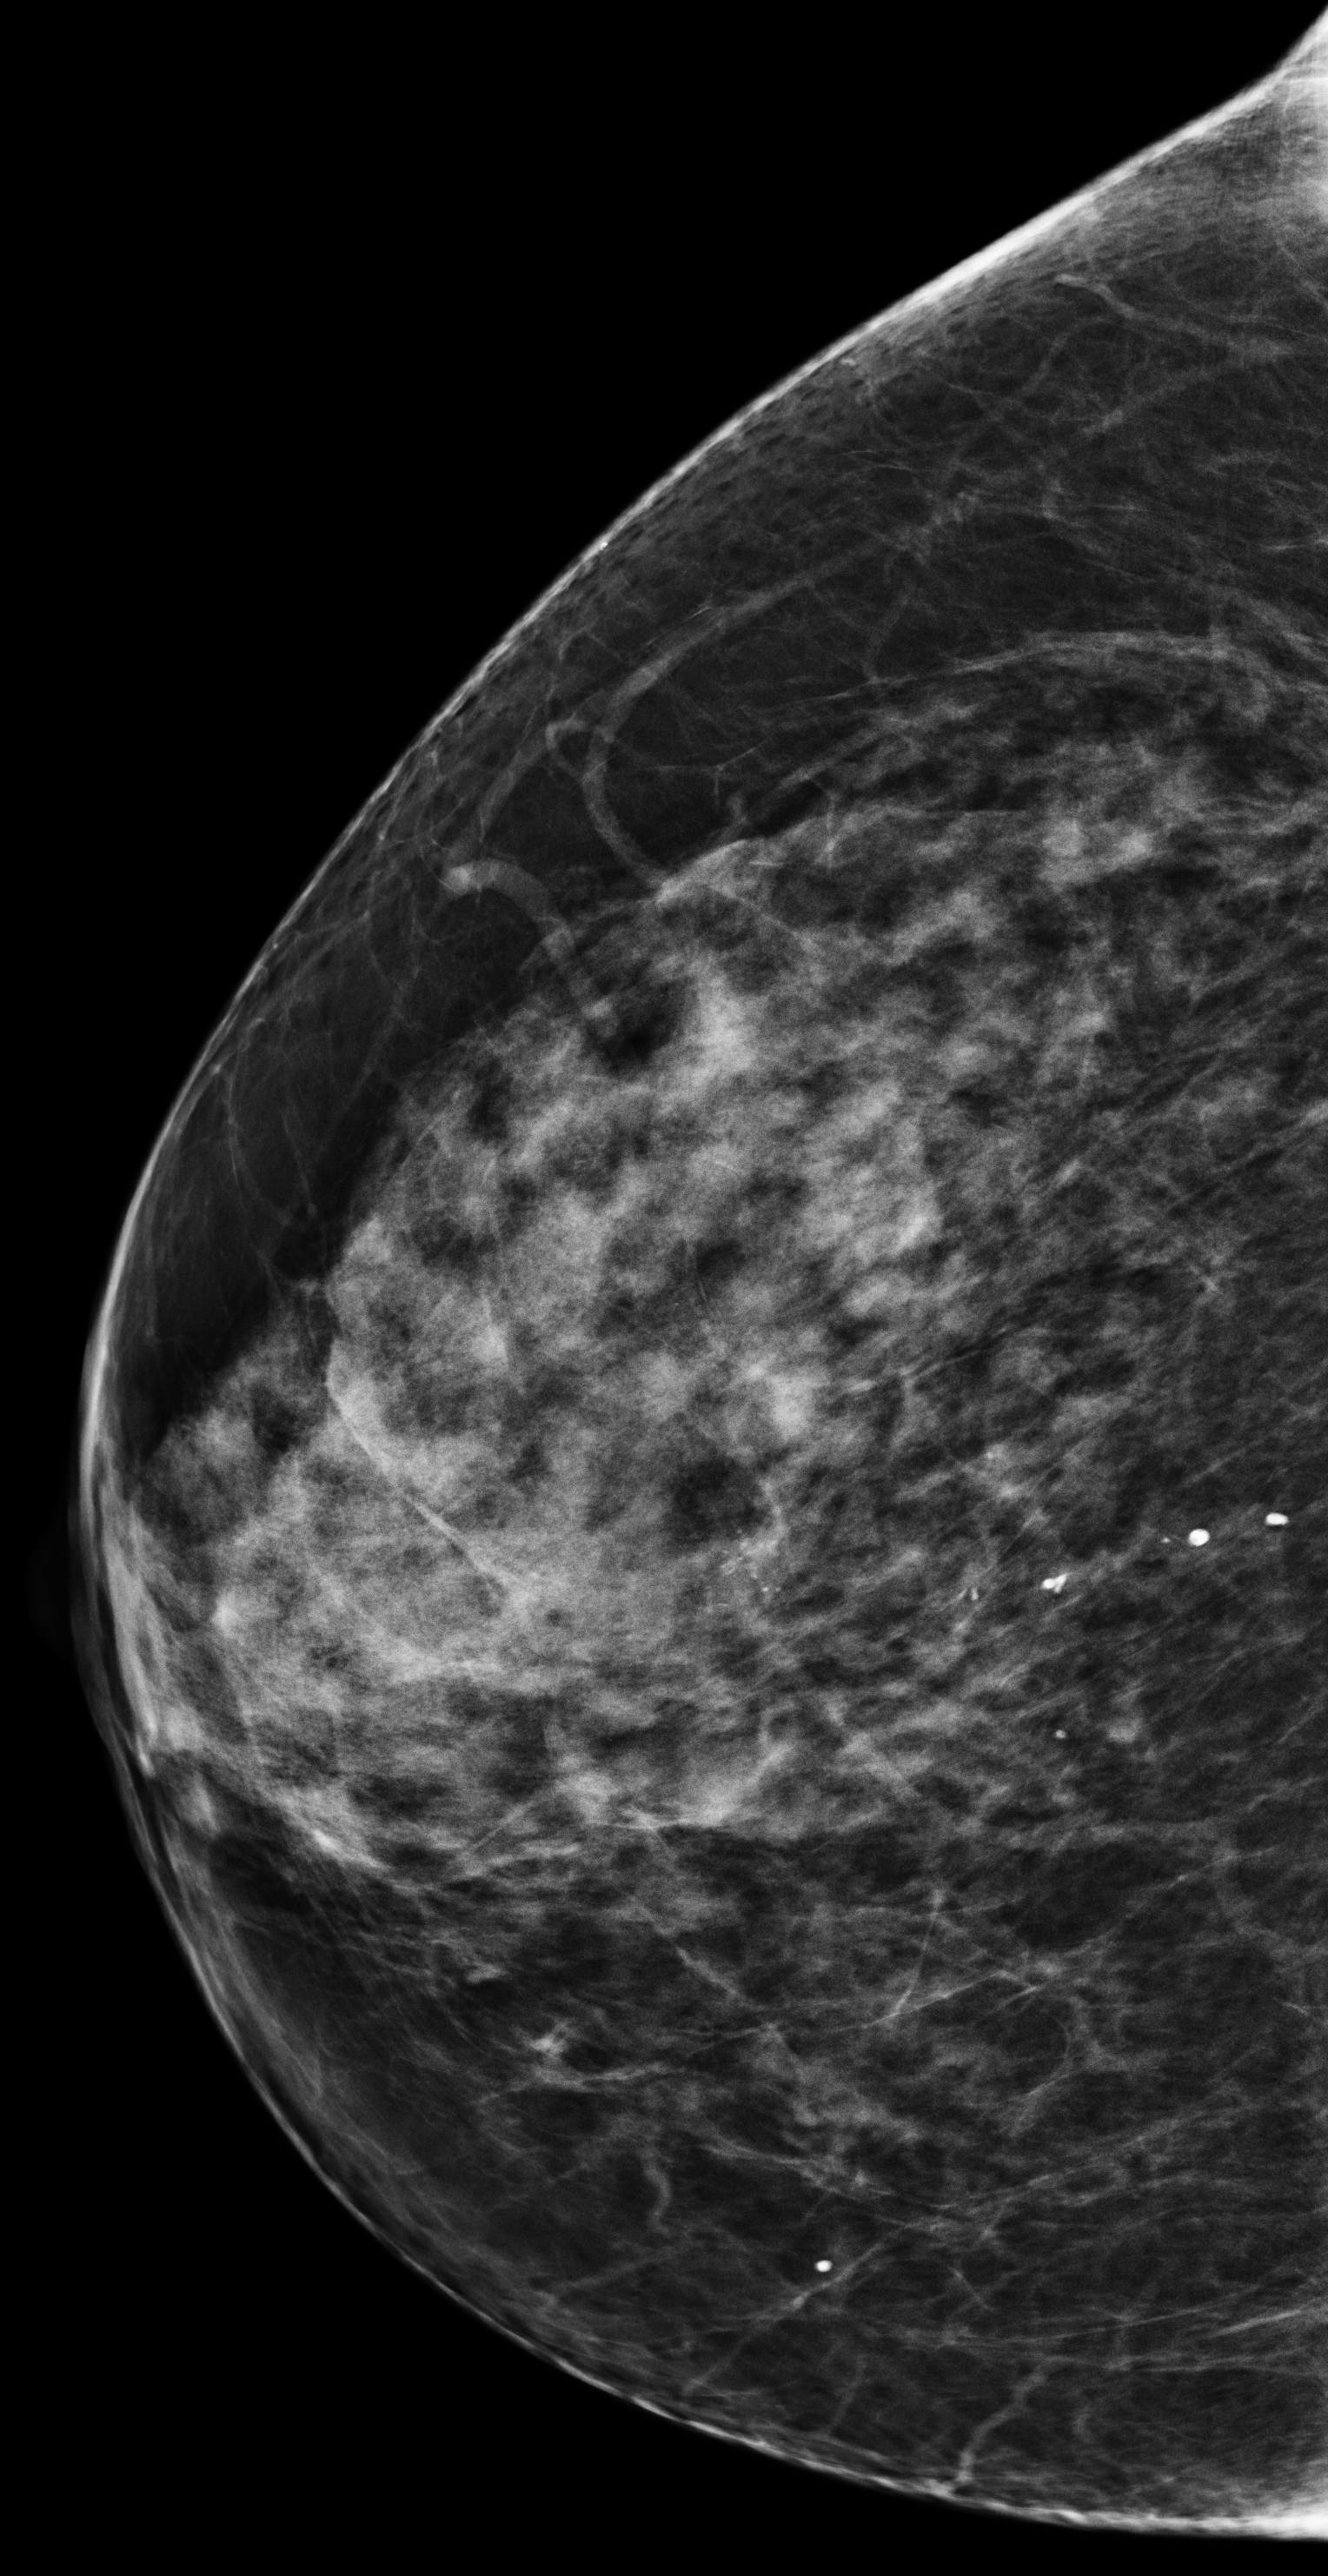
Right craniocaudal (CC) mammogram.
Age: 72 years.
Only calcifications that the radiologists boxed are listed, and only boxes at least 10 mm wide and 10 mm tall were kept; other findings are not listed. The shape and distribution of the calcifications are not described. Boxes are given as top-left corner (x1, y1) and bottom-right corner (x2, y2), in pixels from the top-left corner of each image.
Marked microcalcifications in image 1: {"x1": 627, "y1": 1491, "x2": 820, "y2": 1672}; {"x1": 914, "y1": 1394, "x2": 1103, "y2": 1556}
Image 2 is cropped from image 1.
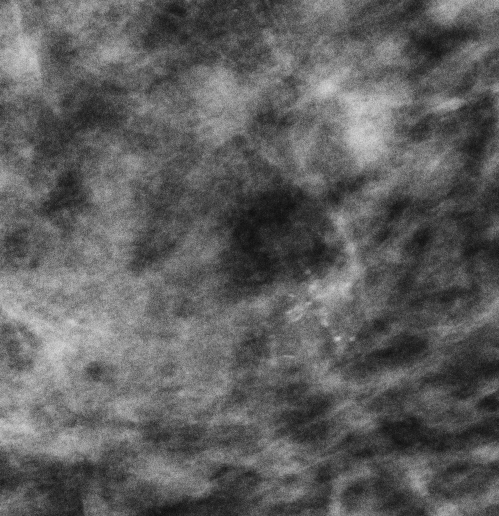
Marked microcalcifications in image 2: {"x1": 179, "y1": 226, "x2": 401, "y2": 434}
Image 2 contains the first of the boxes listed for image 1.
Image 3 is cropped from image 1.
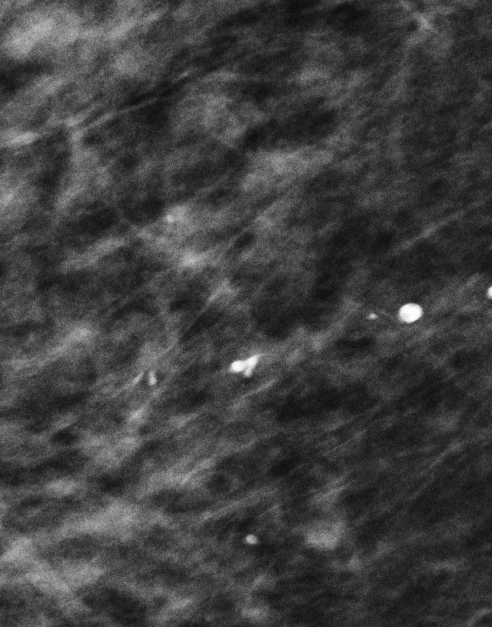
Marked microcalcifications in image 3: {"x1": 83, "y1": 148, "x2": 300, "y2": 334}
Image 3 contains the second of the boxes listed for image 1.